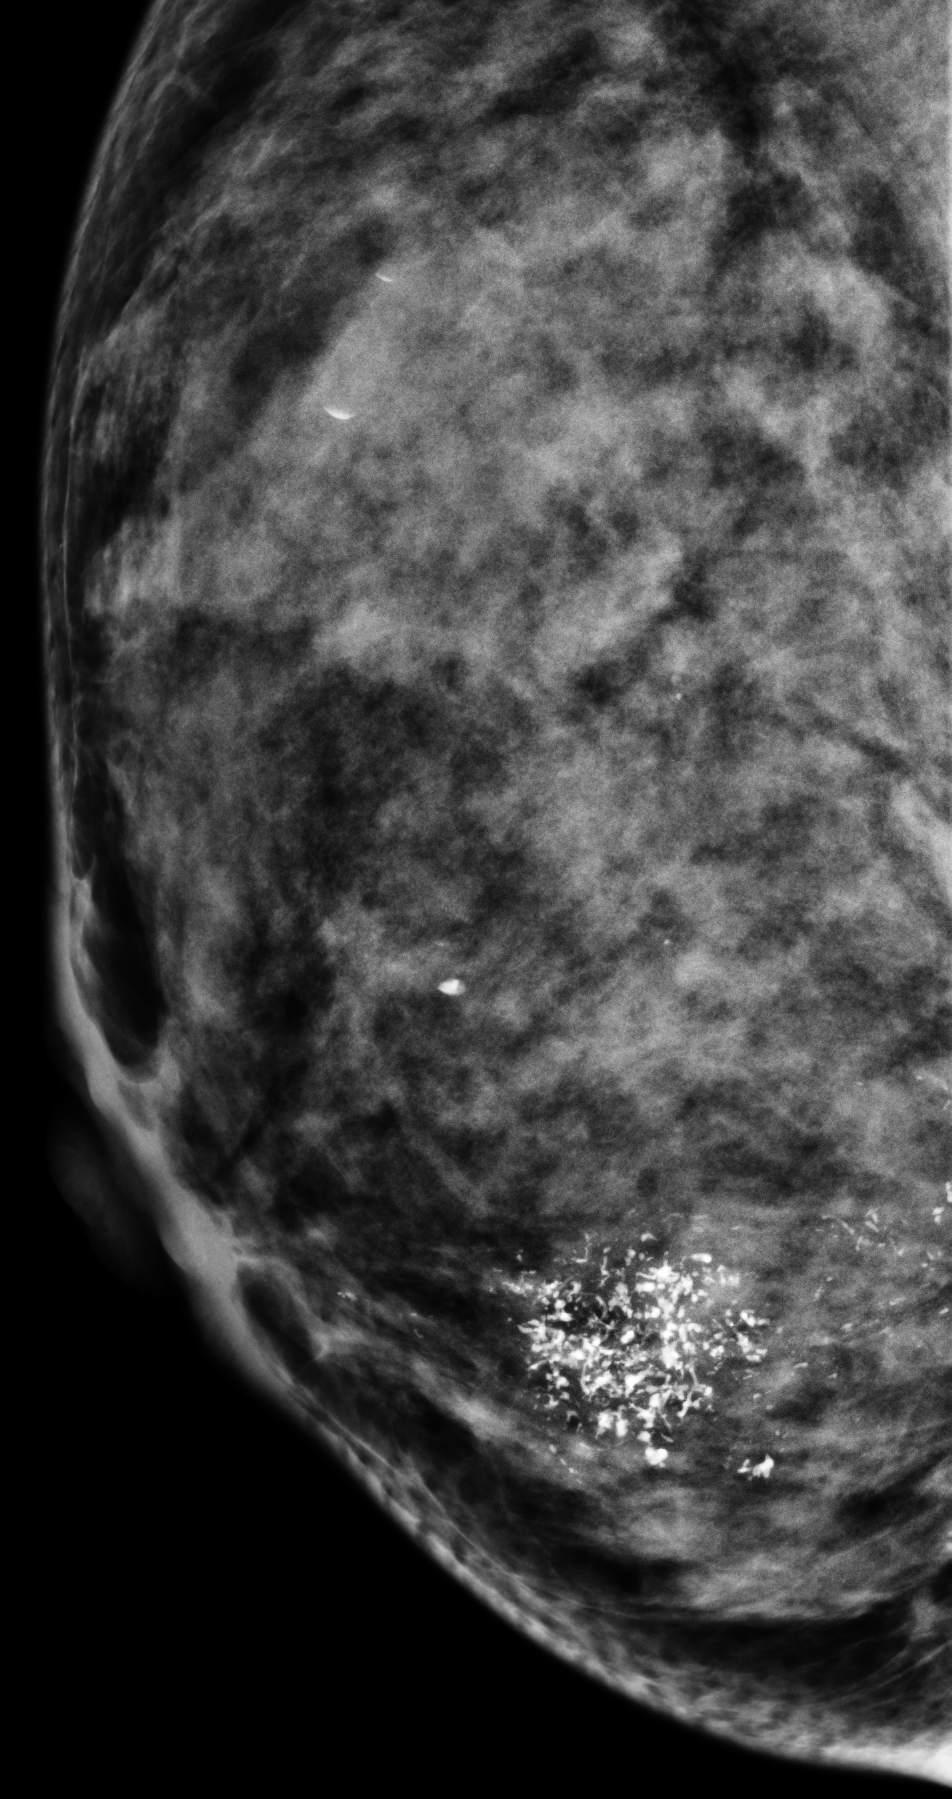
Part of a mammogram, cropped from the full view.
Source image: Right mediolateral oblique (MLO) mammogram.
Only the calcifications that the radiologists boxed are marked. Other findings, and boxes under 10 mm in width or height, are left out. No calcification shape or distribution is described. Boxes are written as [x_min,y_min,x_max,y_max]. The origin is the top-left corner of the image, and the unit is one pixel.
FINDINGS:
In the image, one box marks microcalcifications, at [325,1176,952,1491].